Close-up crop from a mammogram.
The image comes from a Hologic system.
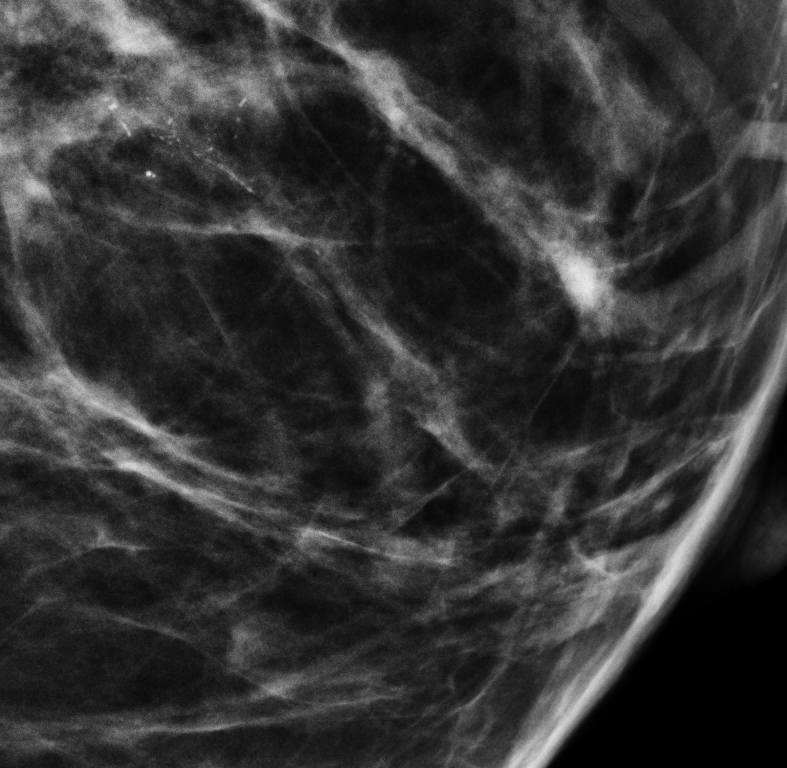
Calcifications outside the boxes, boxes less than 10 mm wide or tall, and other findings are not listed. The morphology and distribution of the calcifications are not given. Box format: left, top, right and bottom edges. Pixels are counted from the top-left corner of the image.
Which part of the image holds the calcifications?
The radiologists marked calcifications: (left=40, top=60, right=304, bottom=227).